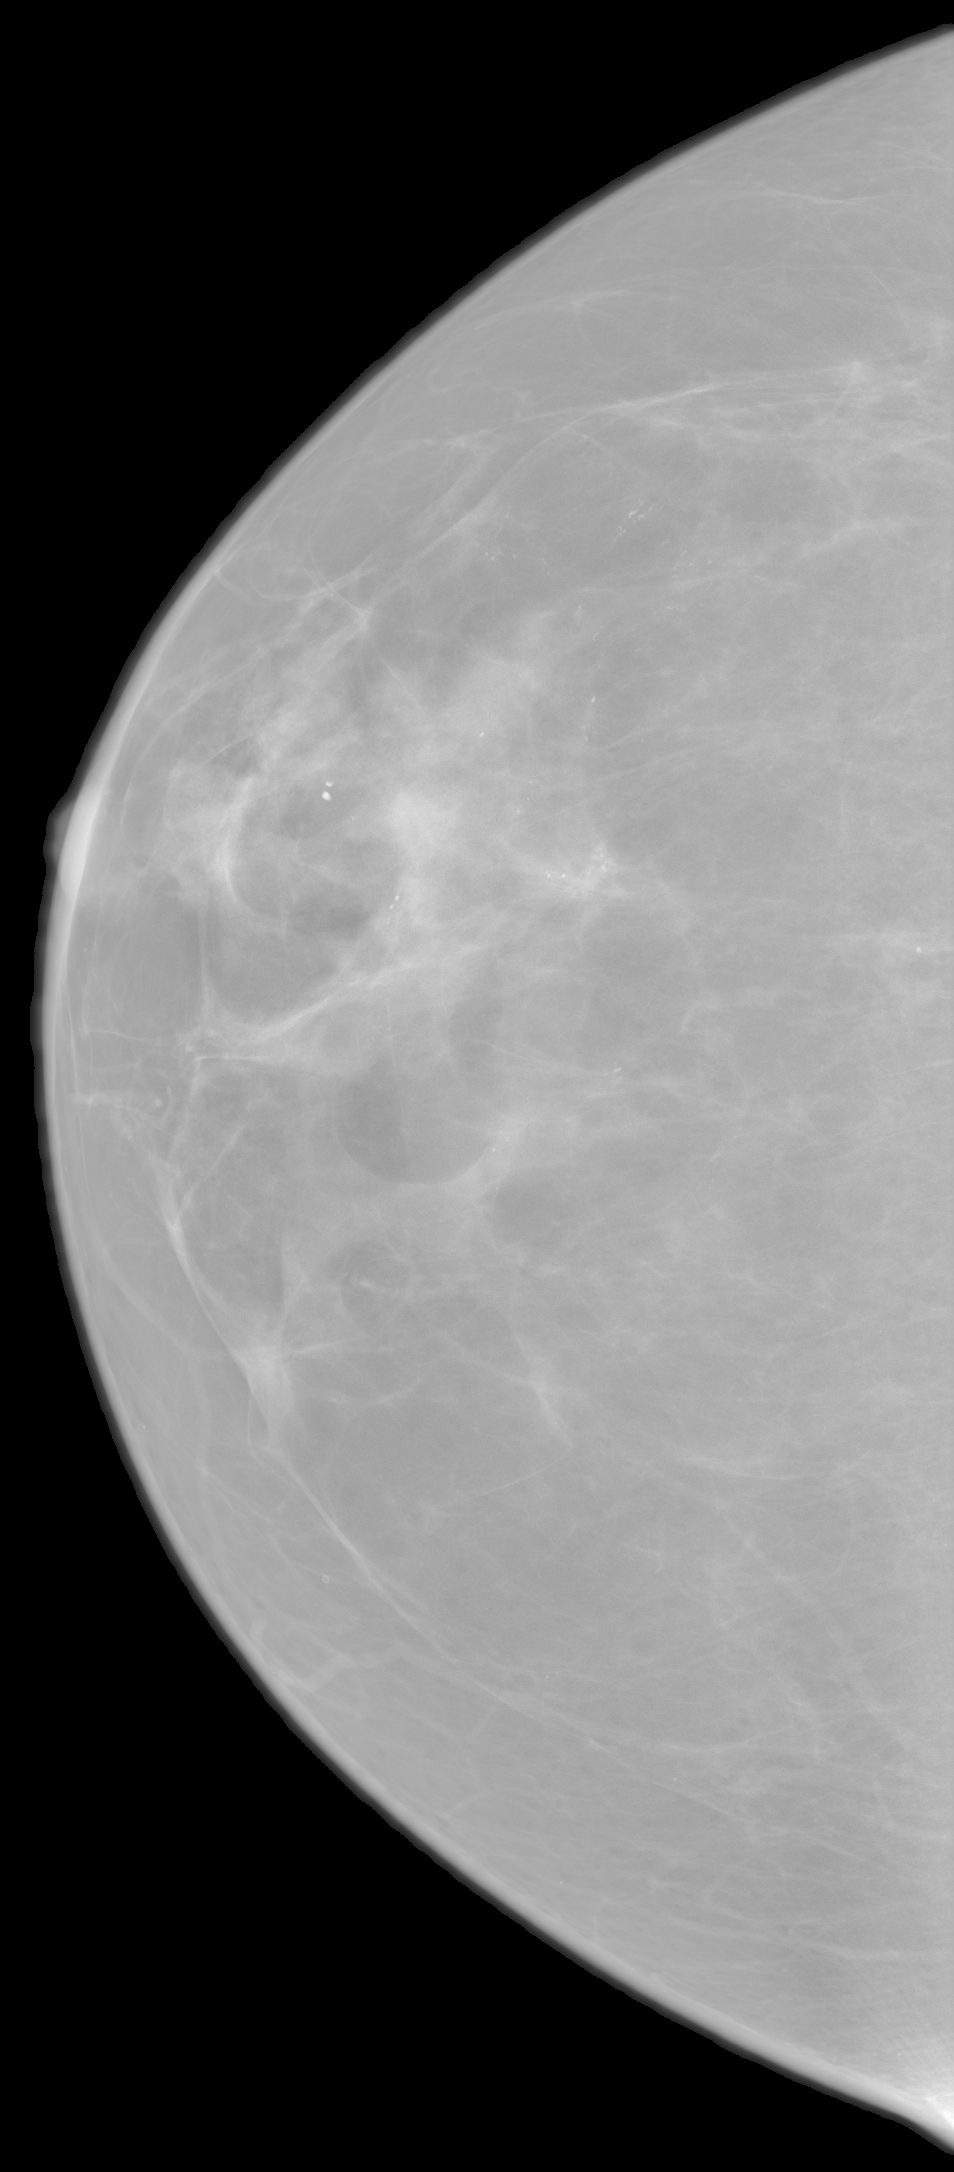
Digital mammography, right breast, CC projection.
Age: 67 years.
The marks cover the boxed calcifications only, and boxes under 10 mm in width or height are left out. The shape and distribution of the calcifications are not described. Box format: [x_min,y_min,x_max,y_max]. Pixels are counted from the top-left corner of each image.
{"image": 1, "finding": "calcifications", "boxes": [[346,456,760,954]]}
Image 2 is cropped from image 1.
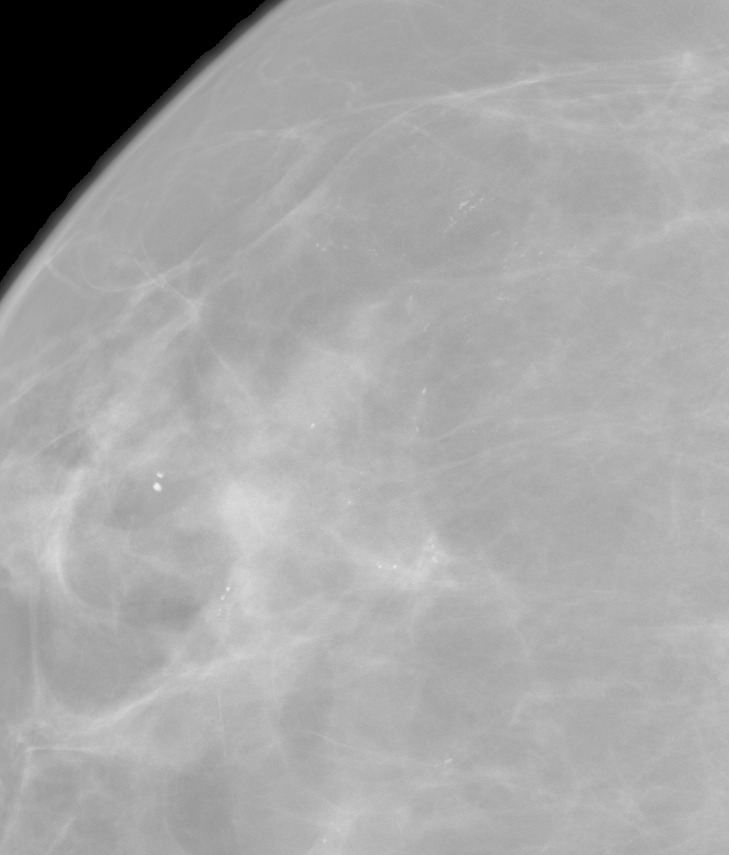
{"image": 2, "finding": "calcifications", "boxes": [[177,147,591,645]]}